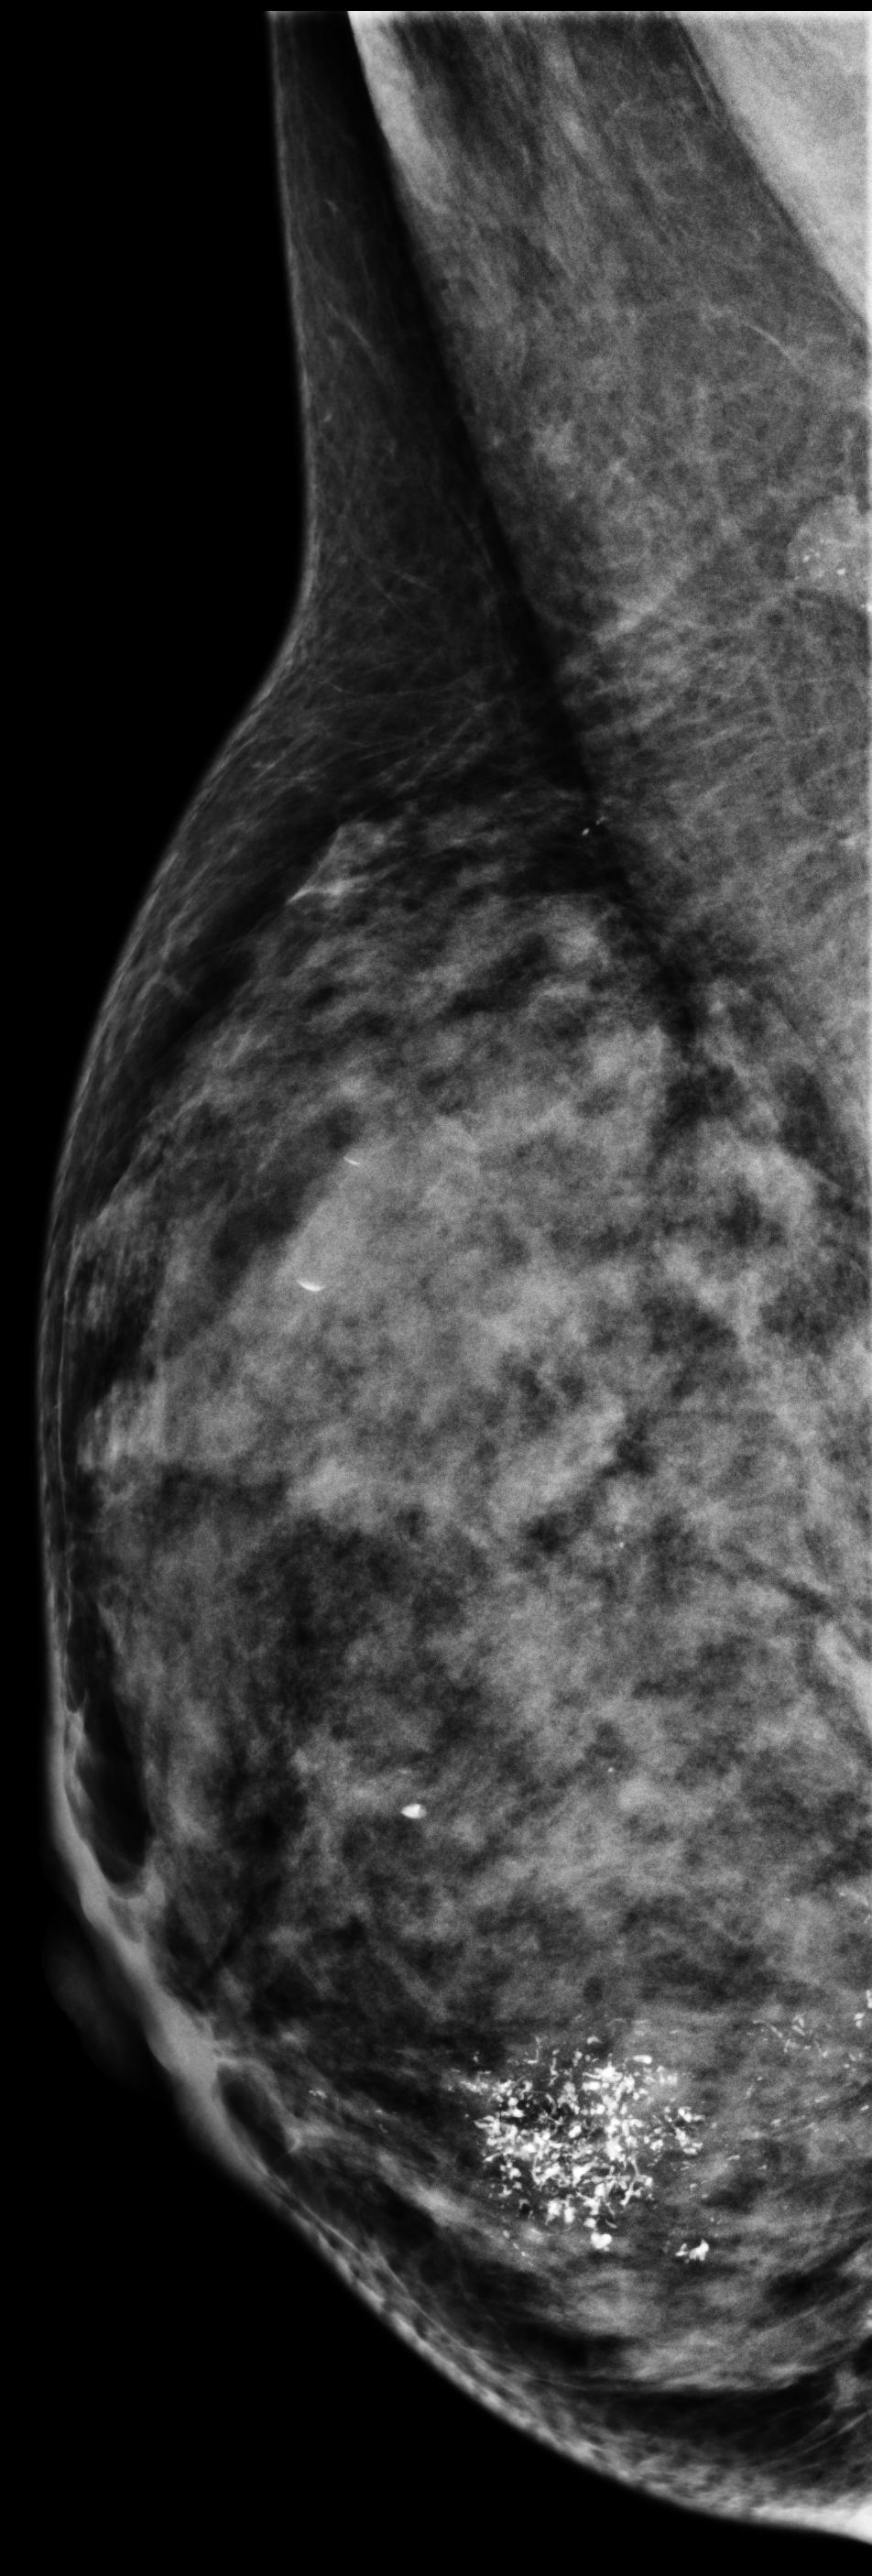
Examination: mammography. Right breast, mediolateral oblique view.
Acquired on a Hologic unit.
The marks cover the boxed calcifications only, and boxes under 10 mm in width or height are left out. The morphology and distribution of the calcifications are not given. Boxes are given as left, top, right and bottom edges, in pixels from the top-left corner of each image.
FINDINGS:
Marked in image 1: calcifications, at (left=298, top=1984, right=872, bottom=2273).
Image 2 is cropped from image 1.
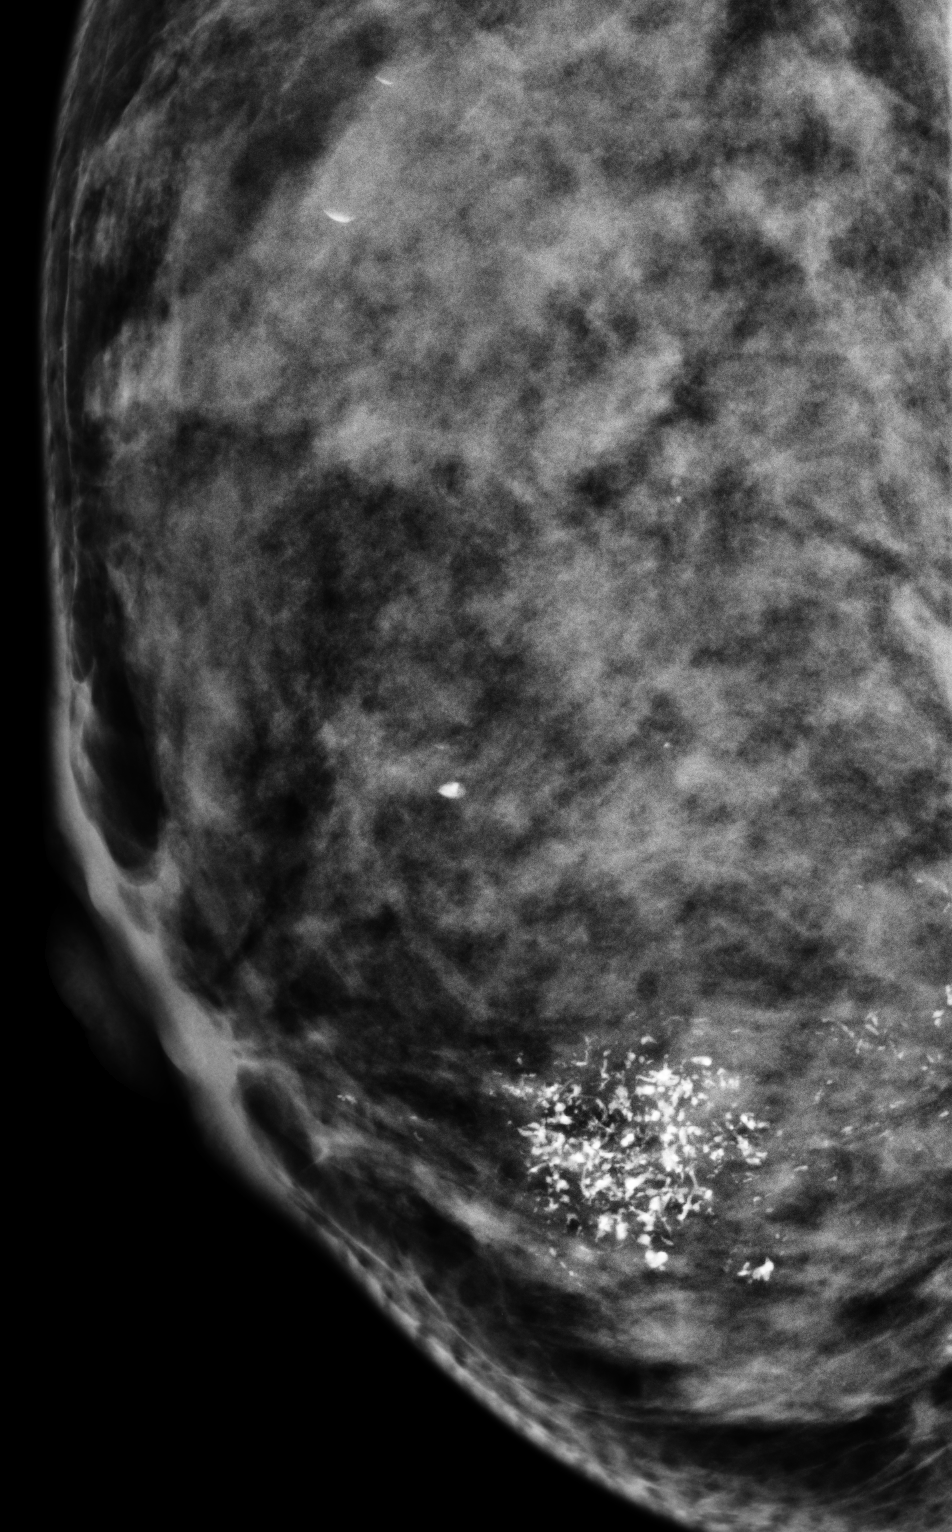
The marked calcifications lie within (left=325, top=979, right=952, bottom=1294) in image 2.